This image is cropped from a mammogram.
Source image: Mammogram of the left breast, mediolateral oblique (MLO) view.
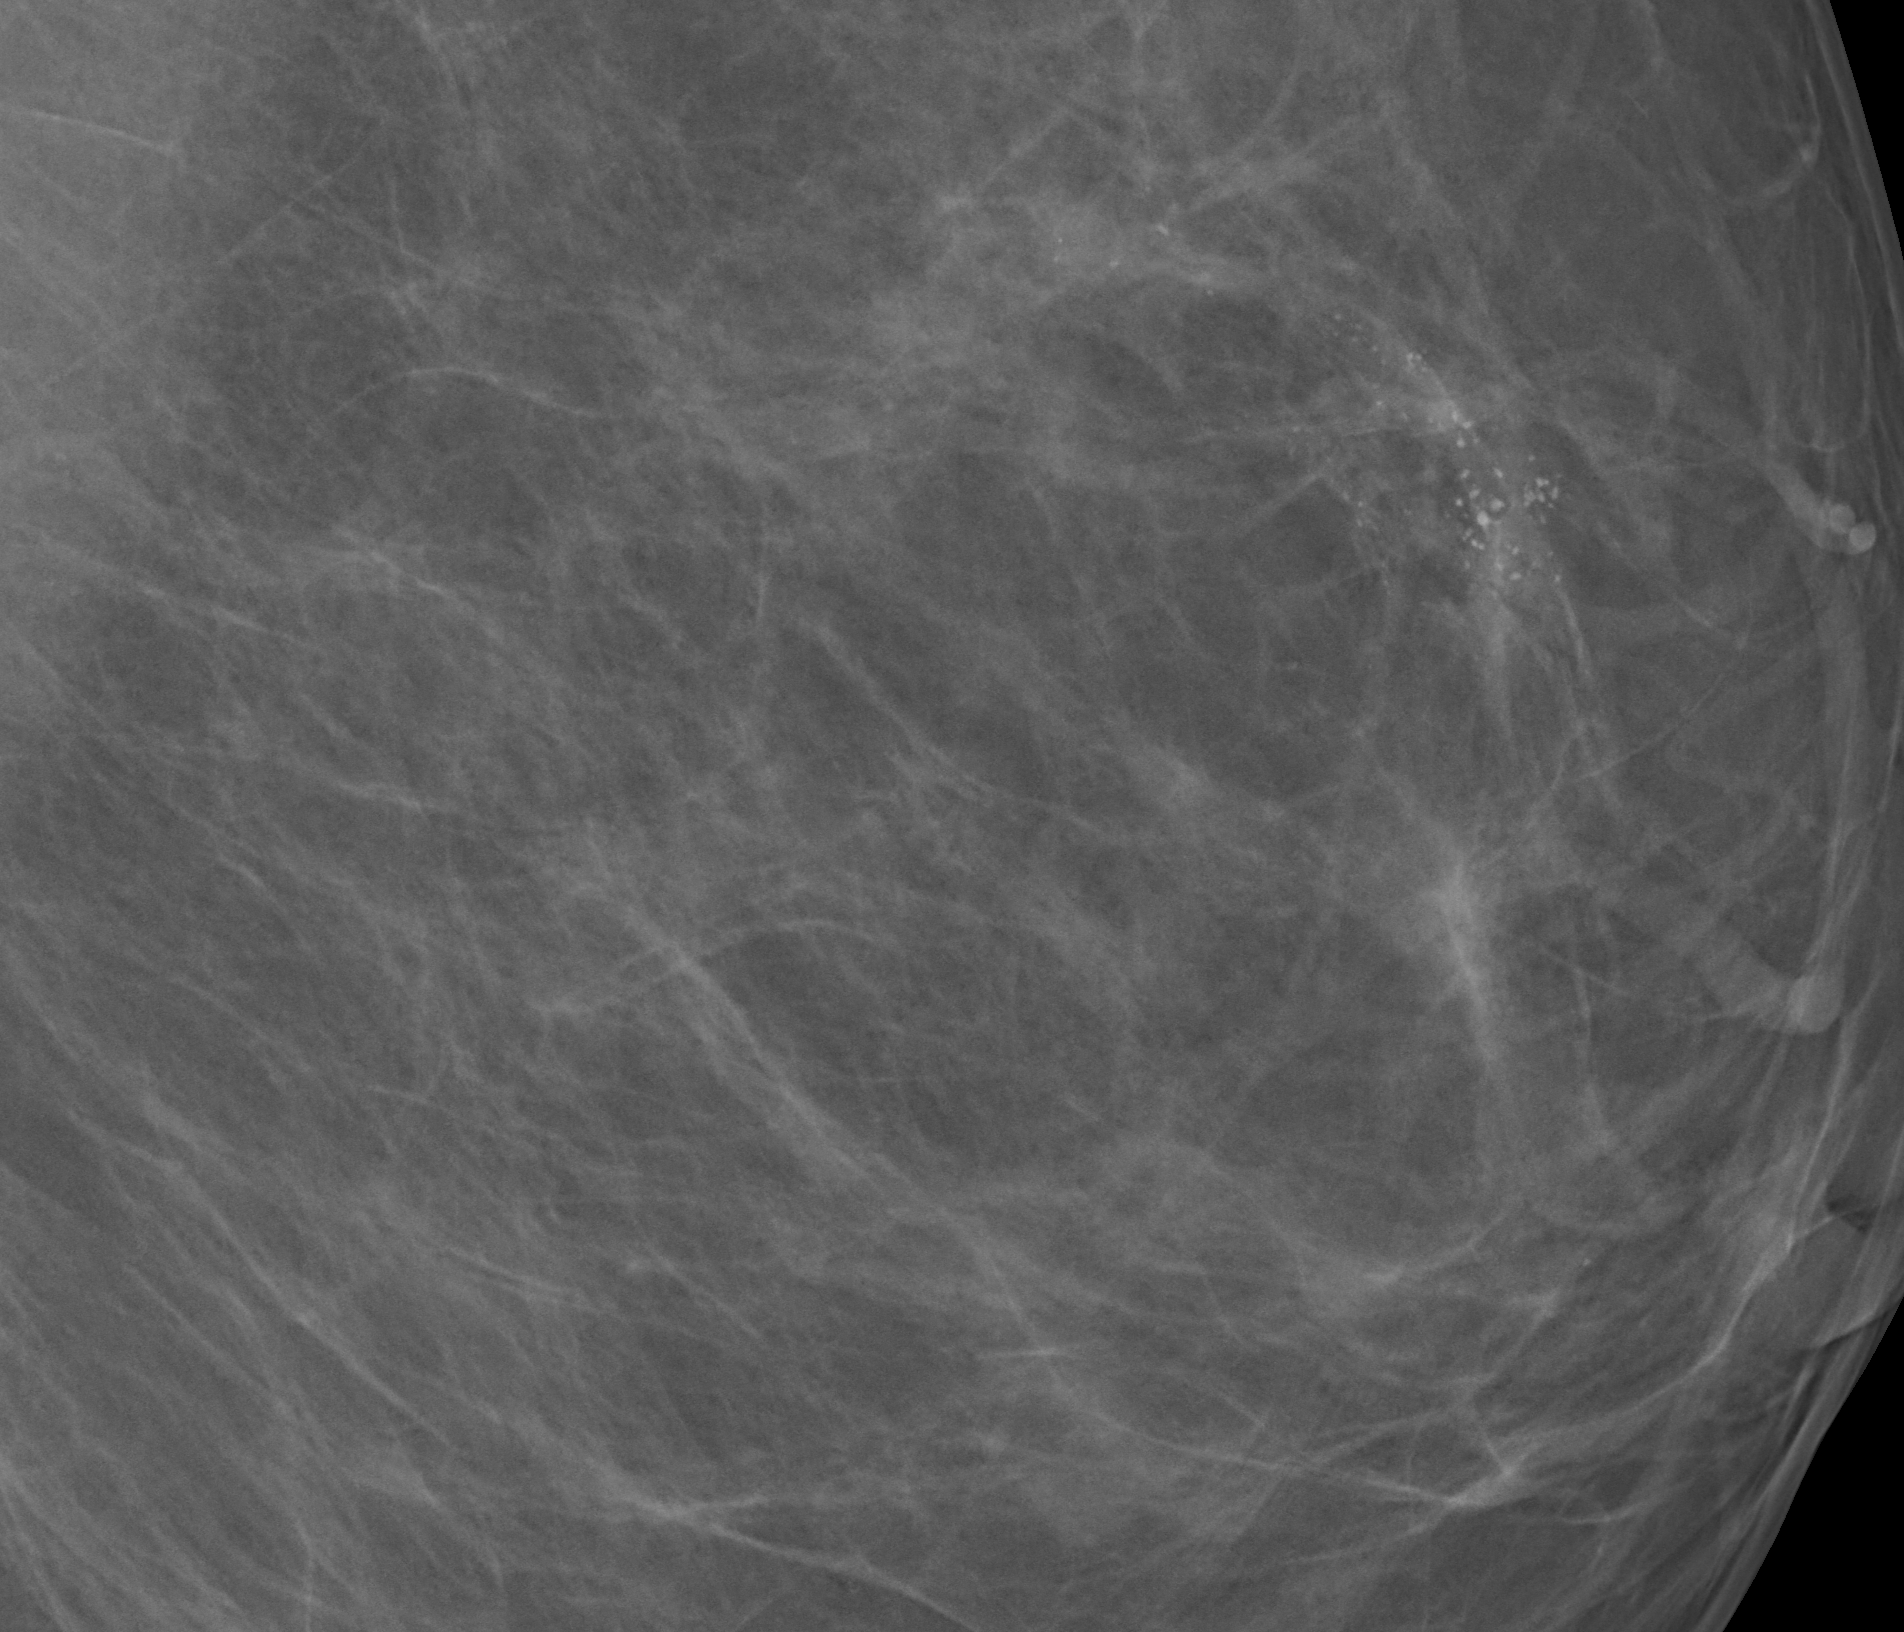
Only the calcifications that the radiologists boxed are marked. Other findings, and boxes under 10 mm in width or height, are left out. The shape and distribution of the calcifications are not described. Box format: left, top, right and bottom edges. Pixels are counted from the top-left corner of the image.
In the image, one box marks calcifications, at {"left": 1040, "top": 176, "right": 1592, "bottom": 694}.